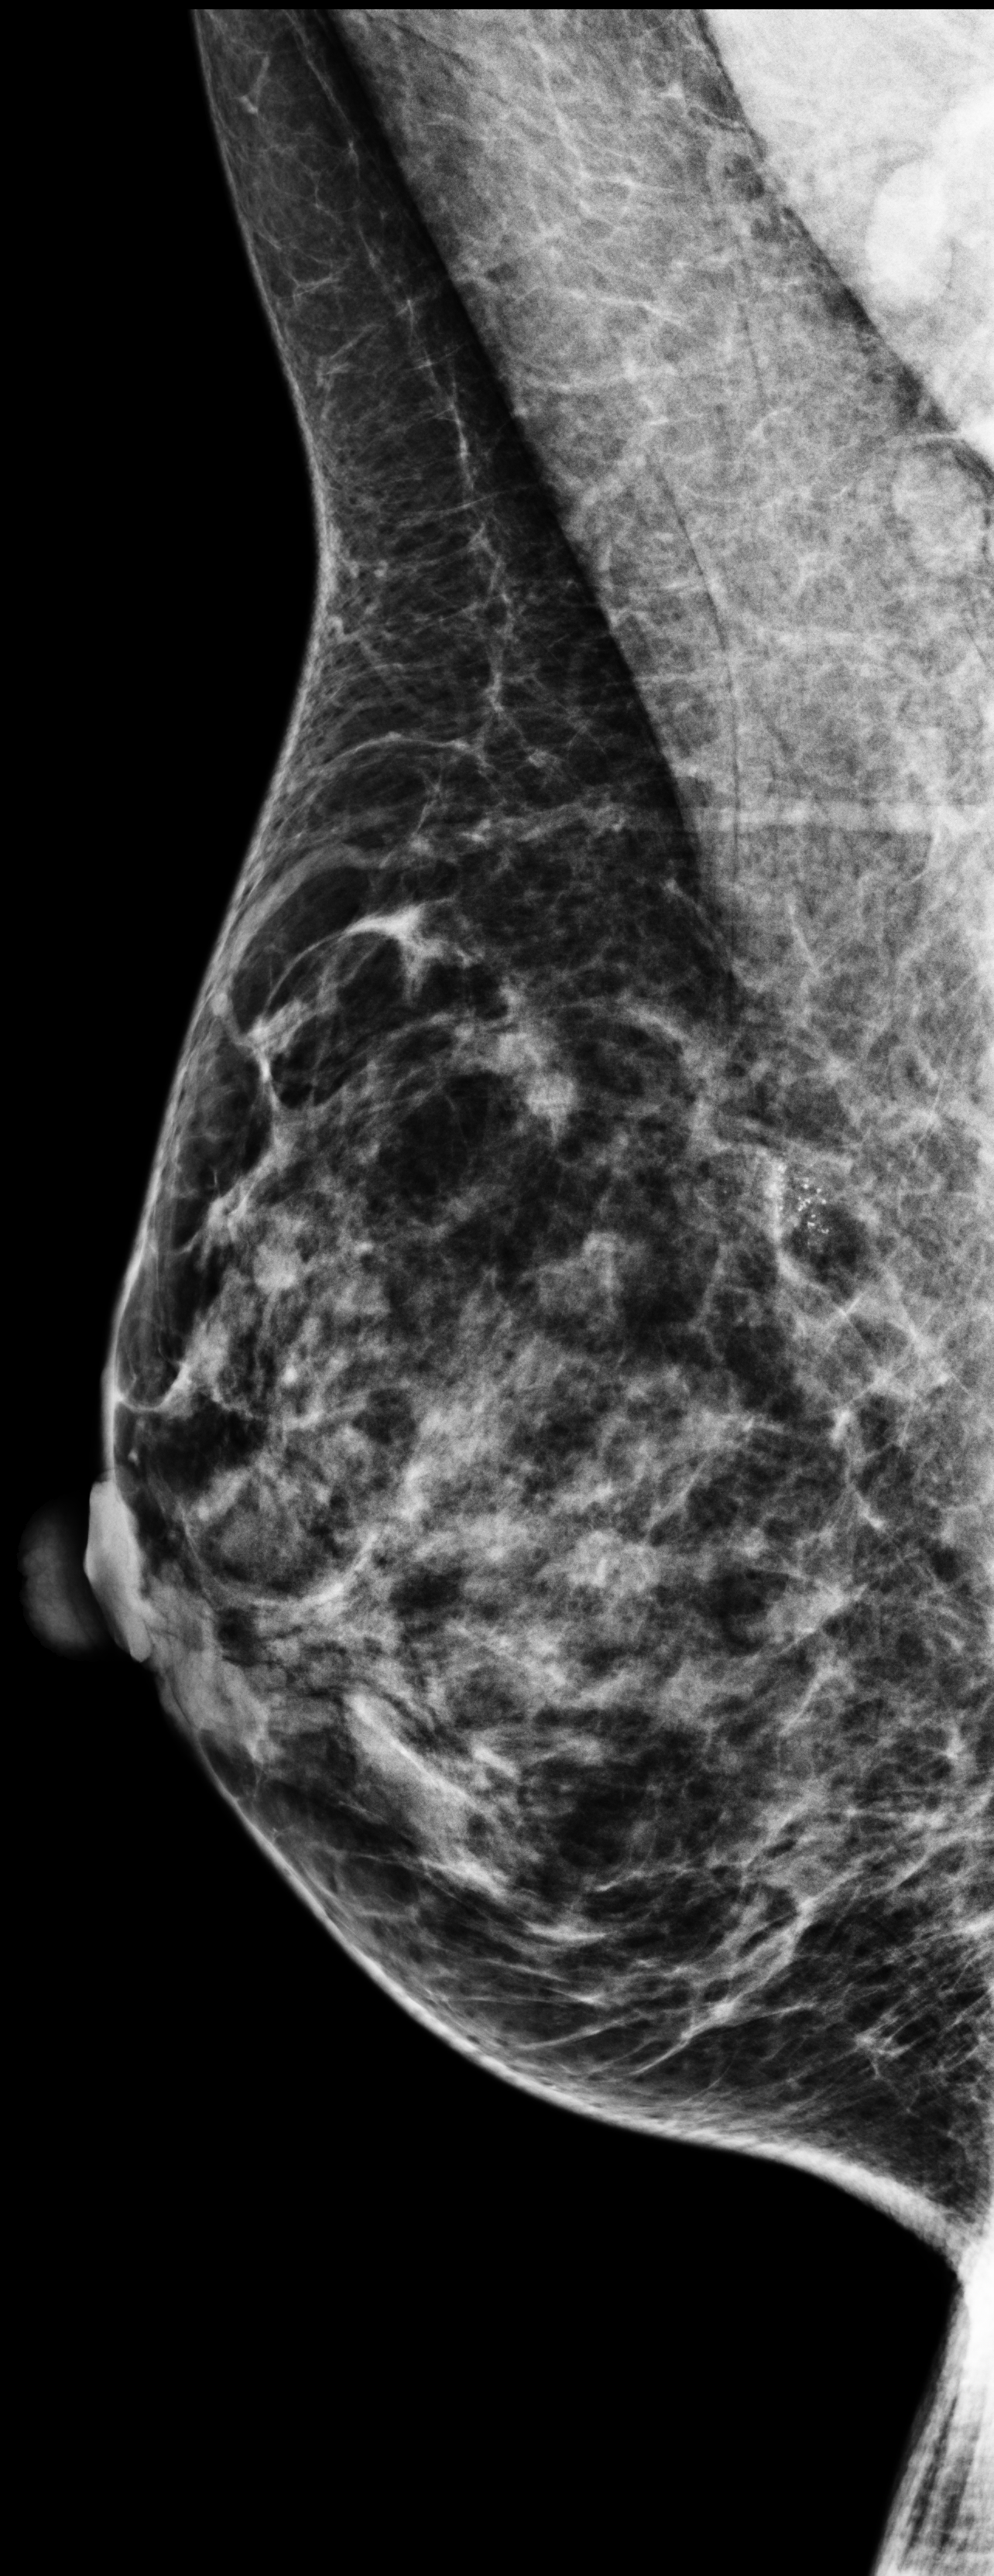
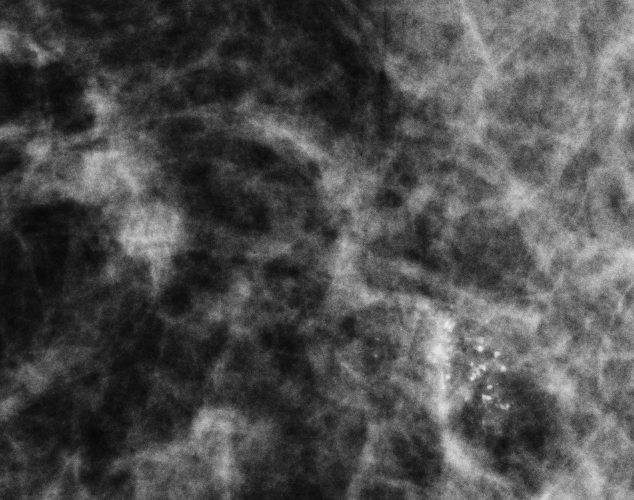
Right mediolateral oblique (MLO) mammogram.
The image comes from a Hologic system.
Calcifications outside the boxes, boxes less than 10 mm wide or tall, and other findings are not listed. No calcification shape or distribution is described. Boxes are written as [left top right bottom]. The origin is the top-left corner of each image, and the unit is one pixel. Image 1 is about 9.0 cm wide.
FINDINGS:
Marked in image 1: calcifications, at [704 1130 844 1266].
Size of the box: about 13 x 12 mm (width x height).
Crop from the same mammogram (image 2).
Within this crop (image 2) the box around the marked calcifications lies at [349 276 529 452].